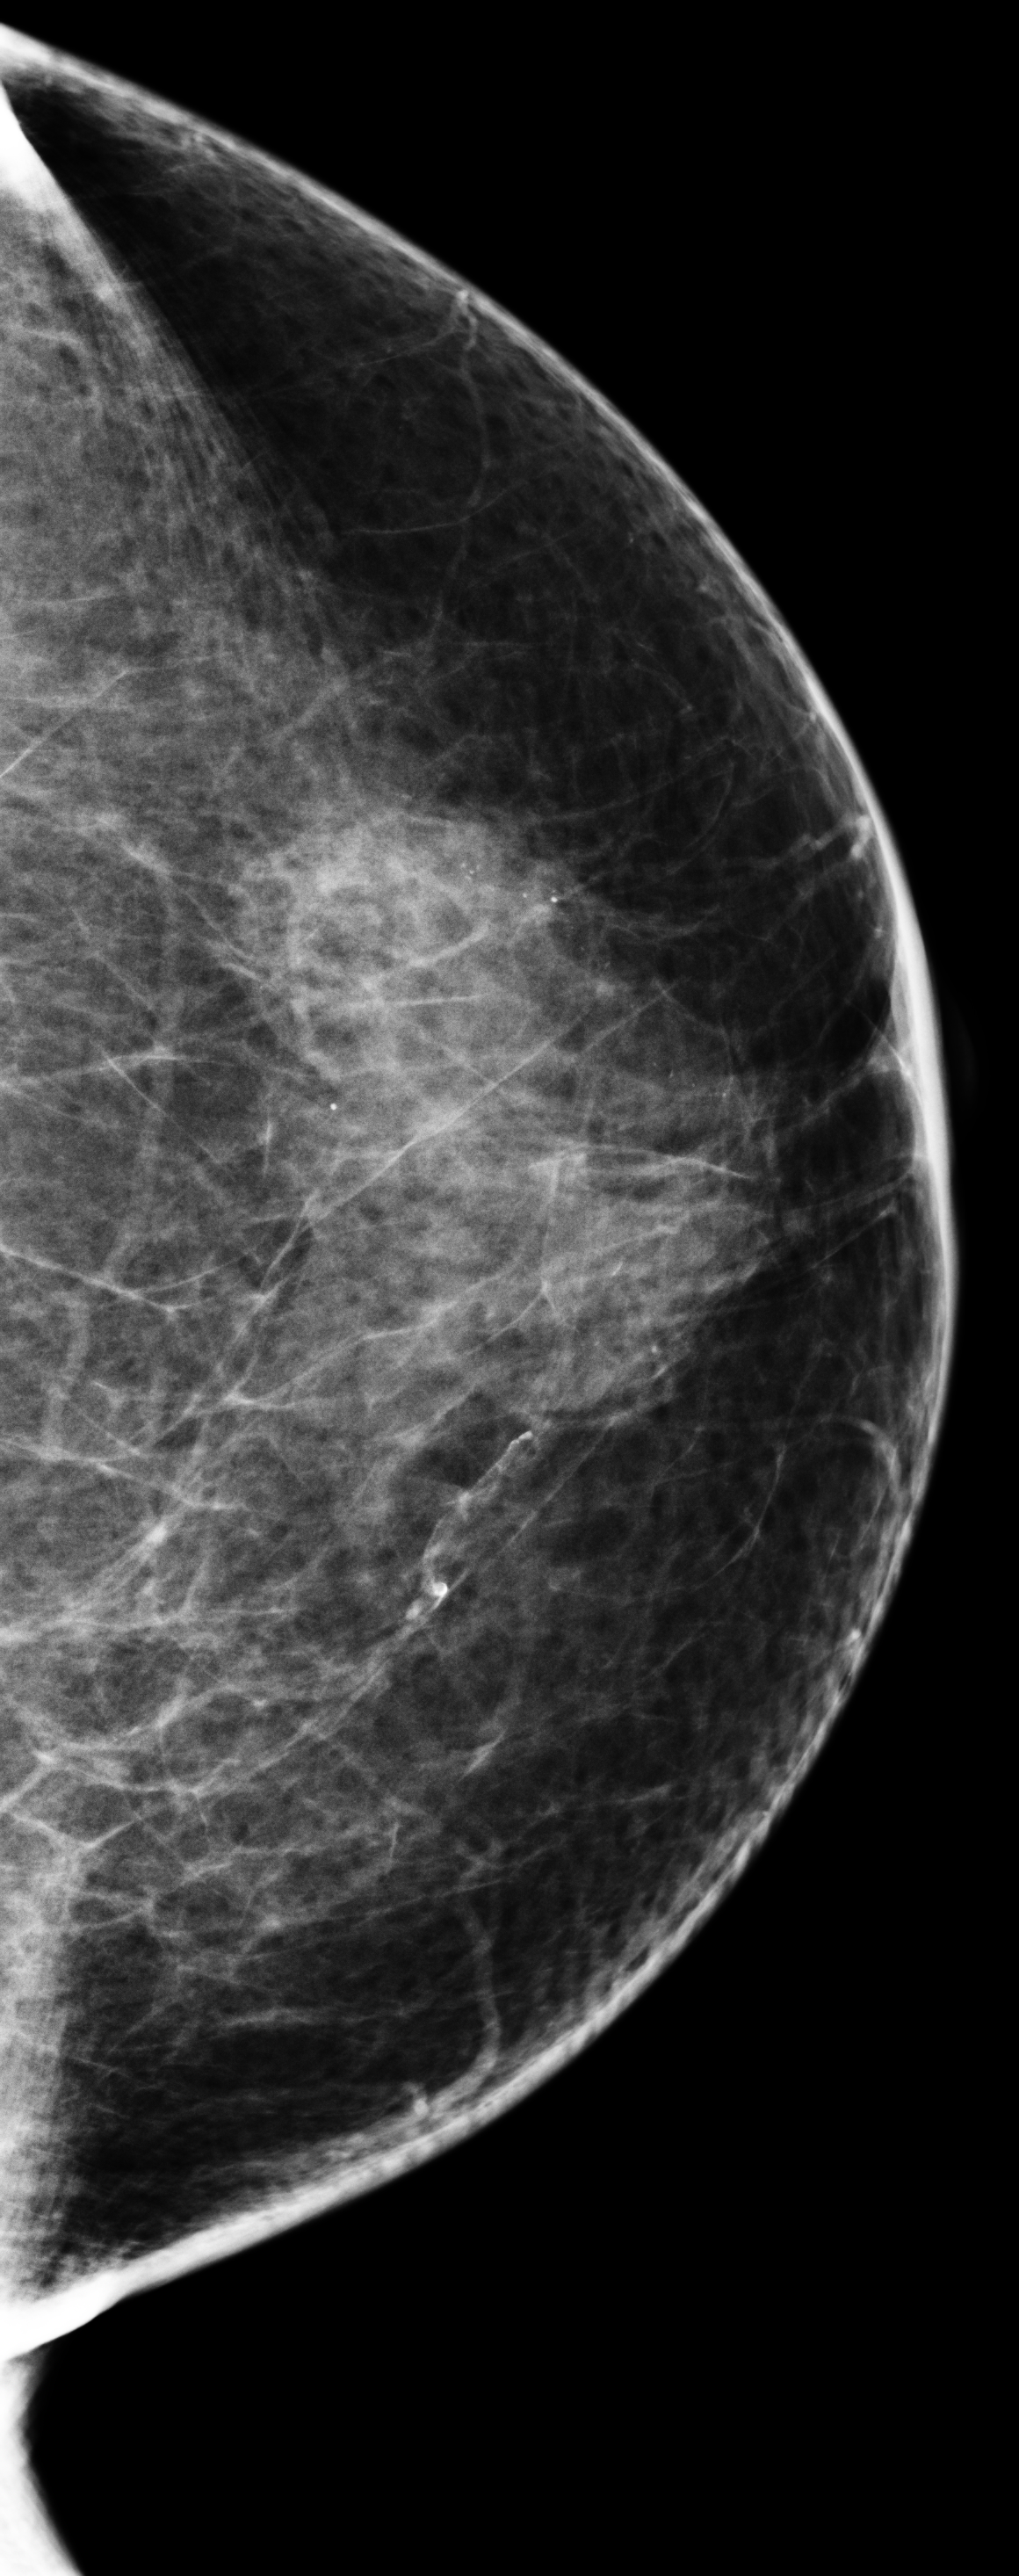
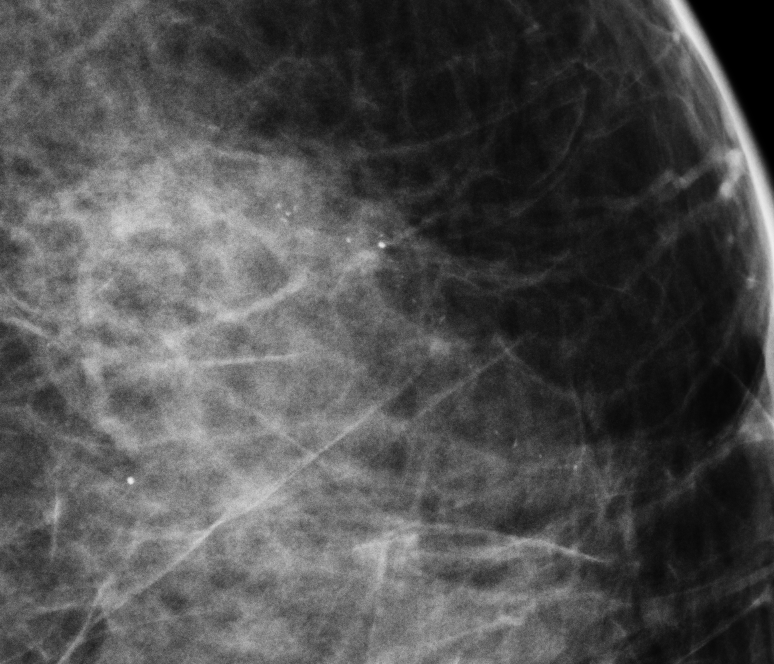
Left CC mammogram.
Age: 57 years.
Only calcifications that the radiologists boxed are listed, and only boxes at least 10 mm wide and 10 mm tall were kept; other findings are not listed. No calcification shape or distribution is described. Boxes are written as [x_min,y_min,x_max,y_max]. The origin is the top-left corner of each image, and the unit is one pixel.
In image 1, one box marks calcifications, at [432,816,769,1117].
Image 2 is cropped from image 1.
Within this crop (image 2) the box around the marked calcifications lies at [243,150,626,492].